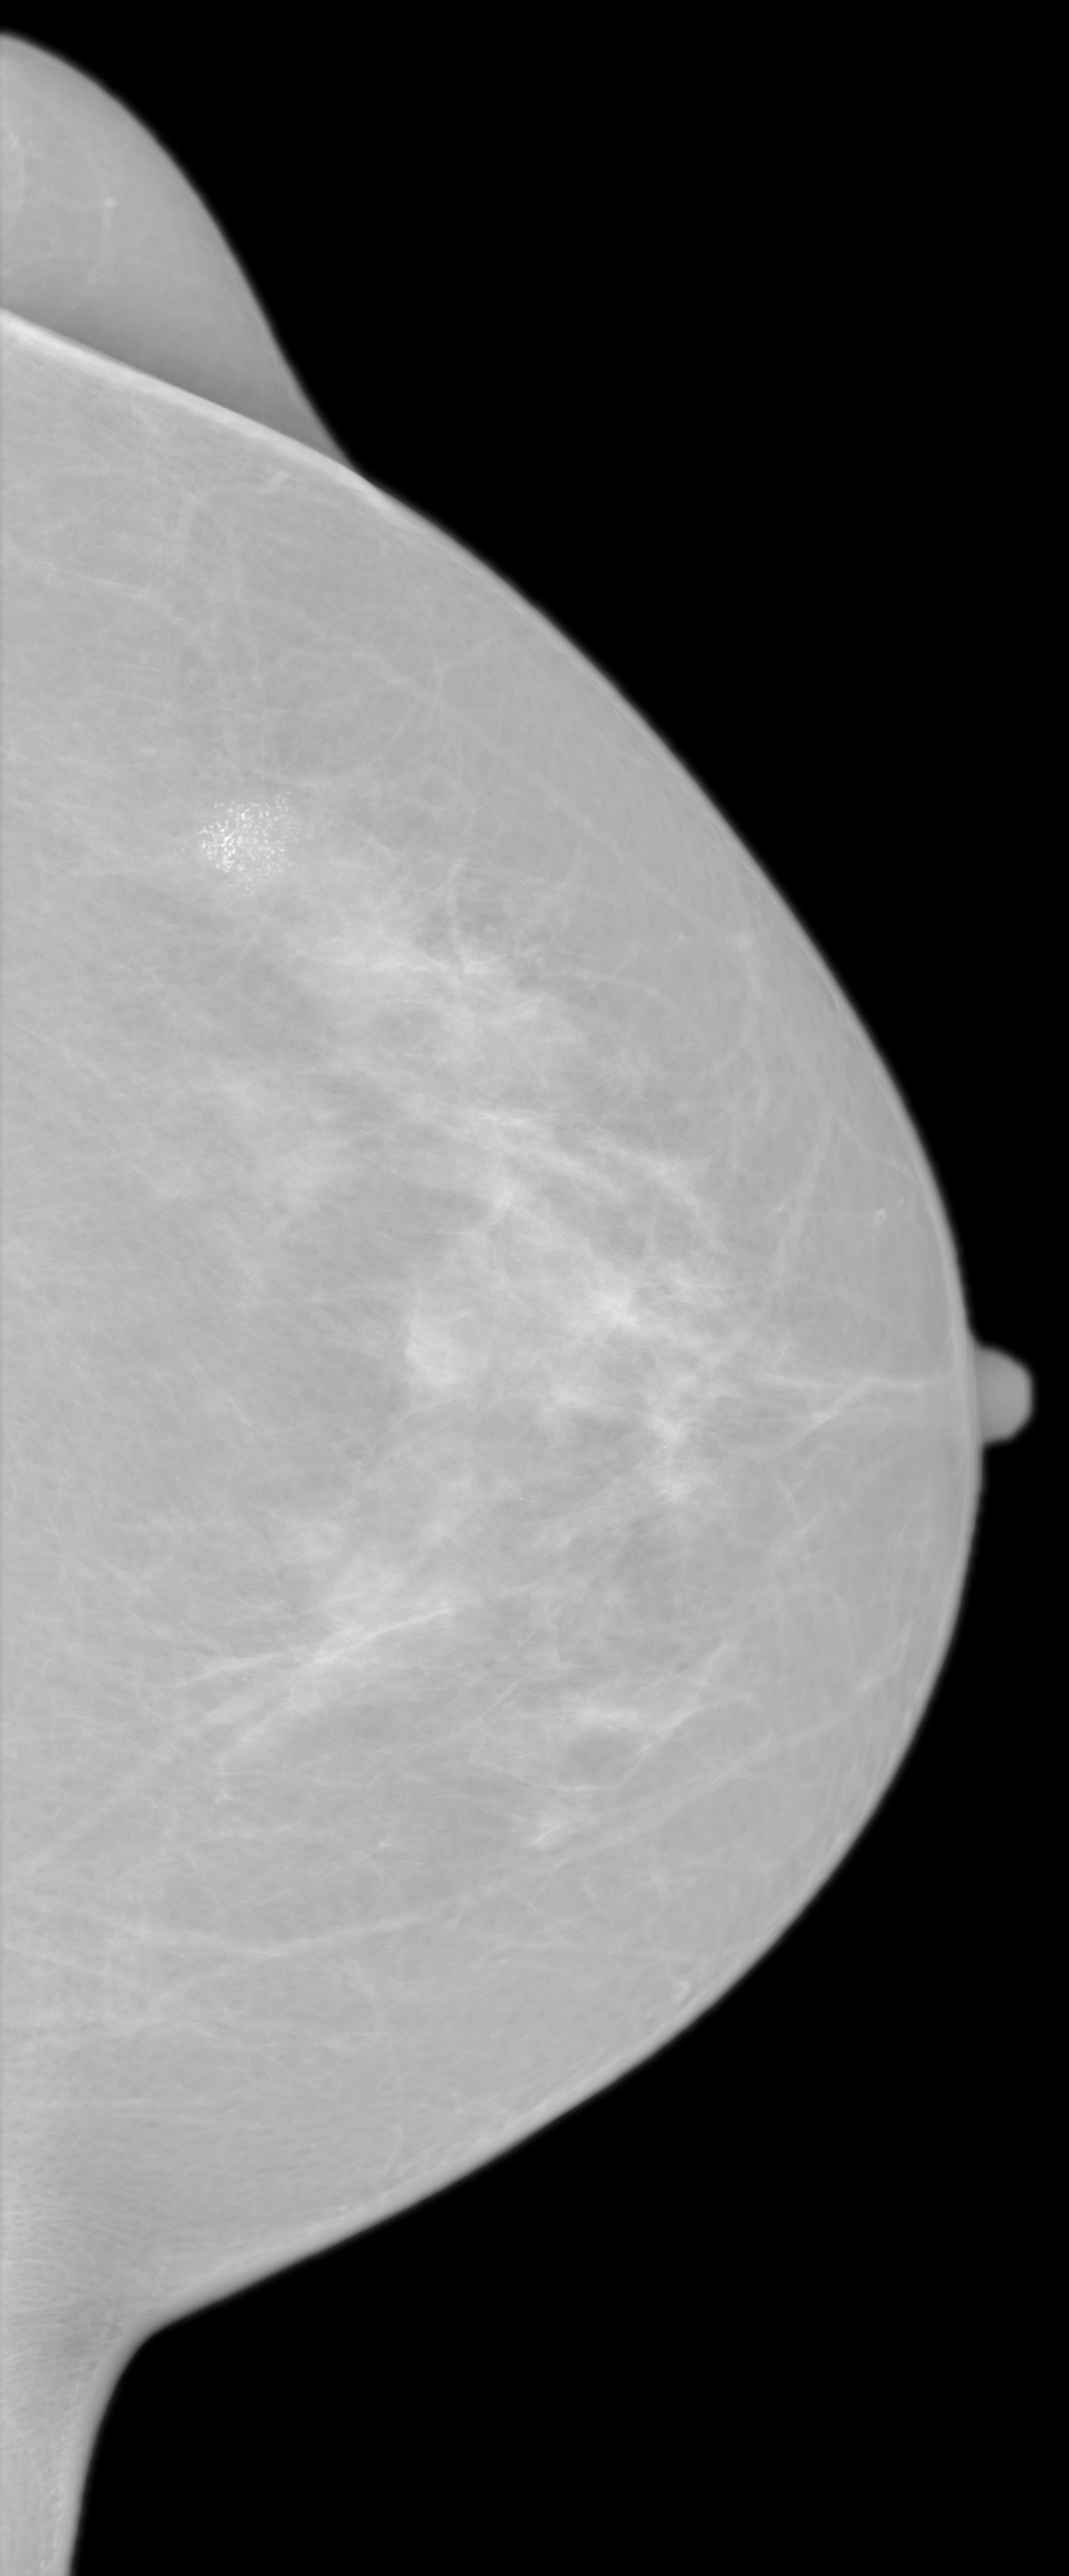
Mammogram of the left breast, craniocaudal (CC) view.
Mammography unit: GE.
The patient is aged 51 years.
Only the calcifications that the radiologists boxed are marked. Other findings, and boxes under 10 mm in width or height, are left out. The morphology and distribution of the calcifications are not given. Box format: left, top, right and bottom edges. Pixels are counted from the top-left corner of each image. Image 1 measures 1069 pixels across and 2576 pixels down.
Marked in image 1: calcifications, at (left=193, top=793, right=309, bottom=900).
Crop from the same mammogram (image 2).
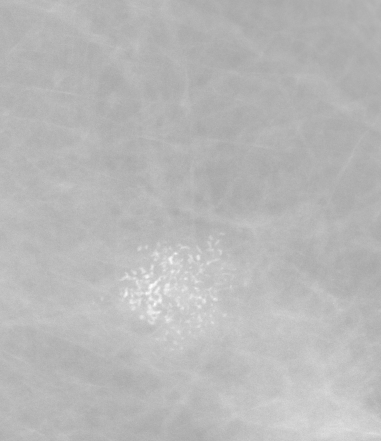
Within this crop (image 2) the box around the marked calcifications lies at (left=113, top=234, right=245, bottom=356).